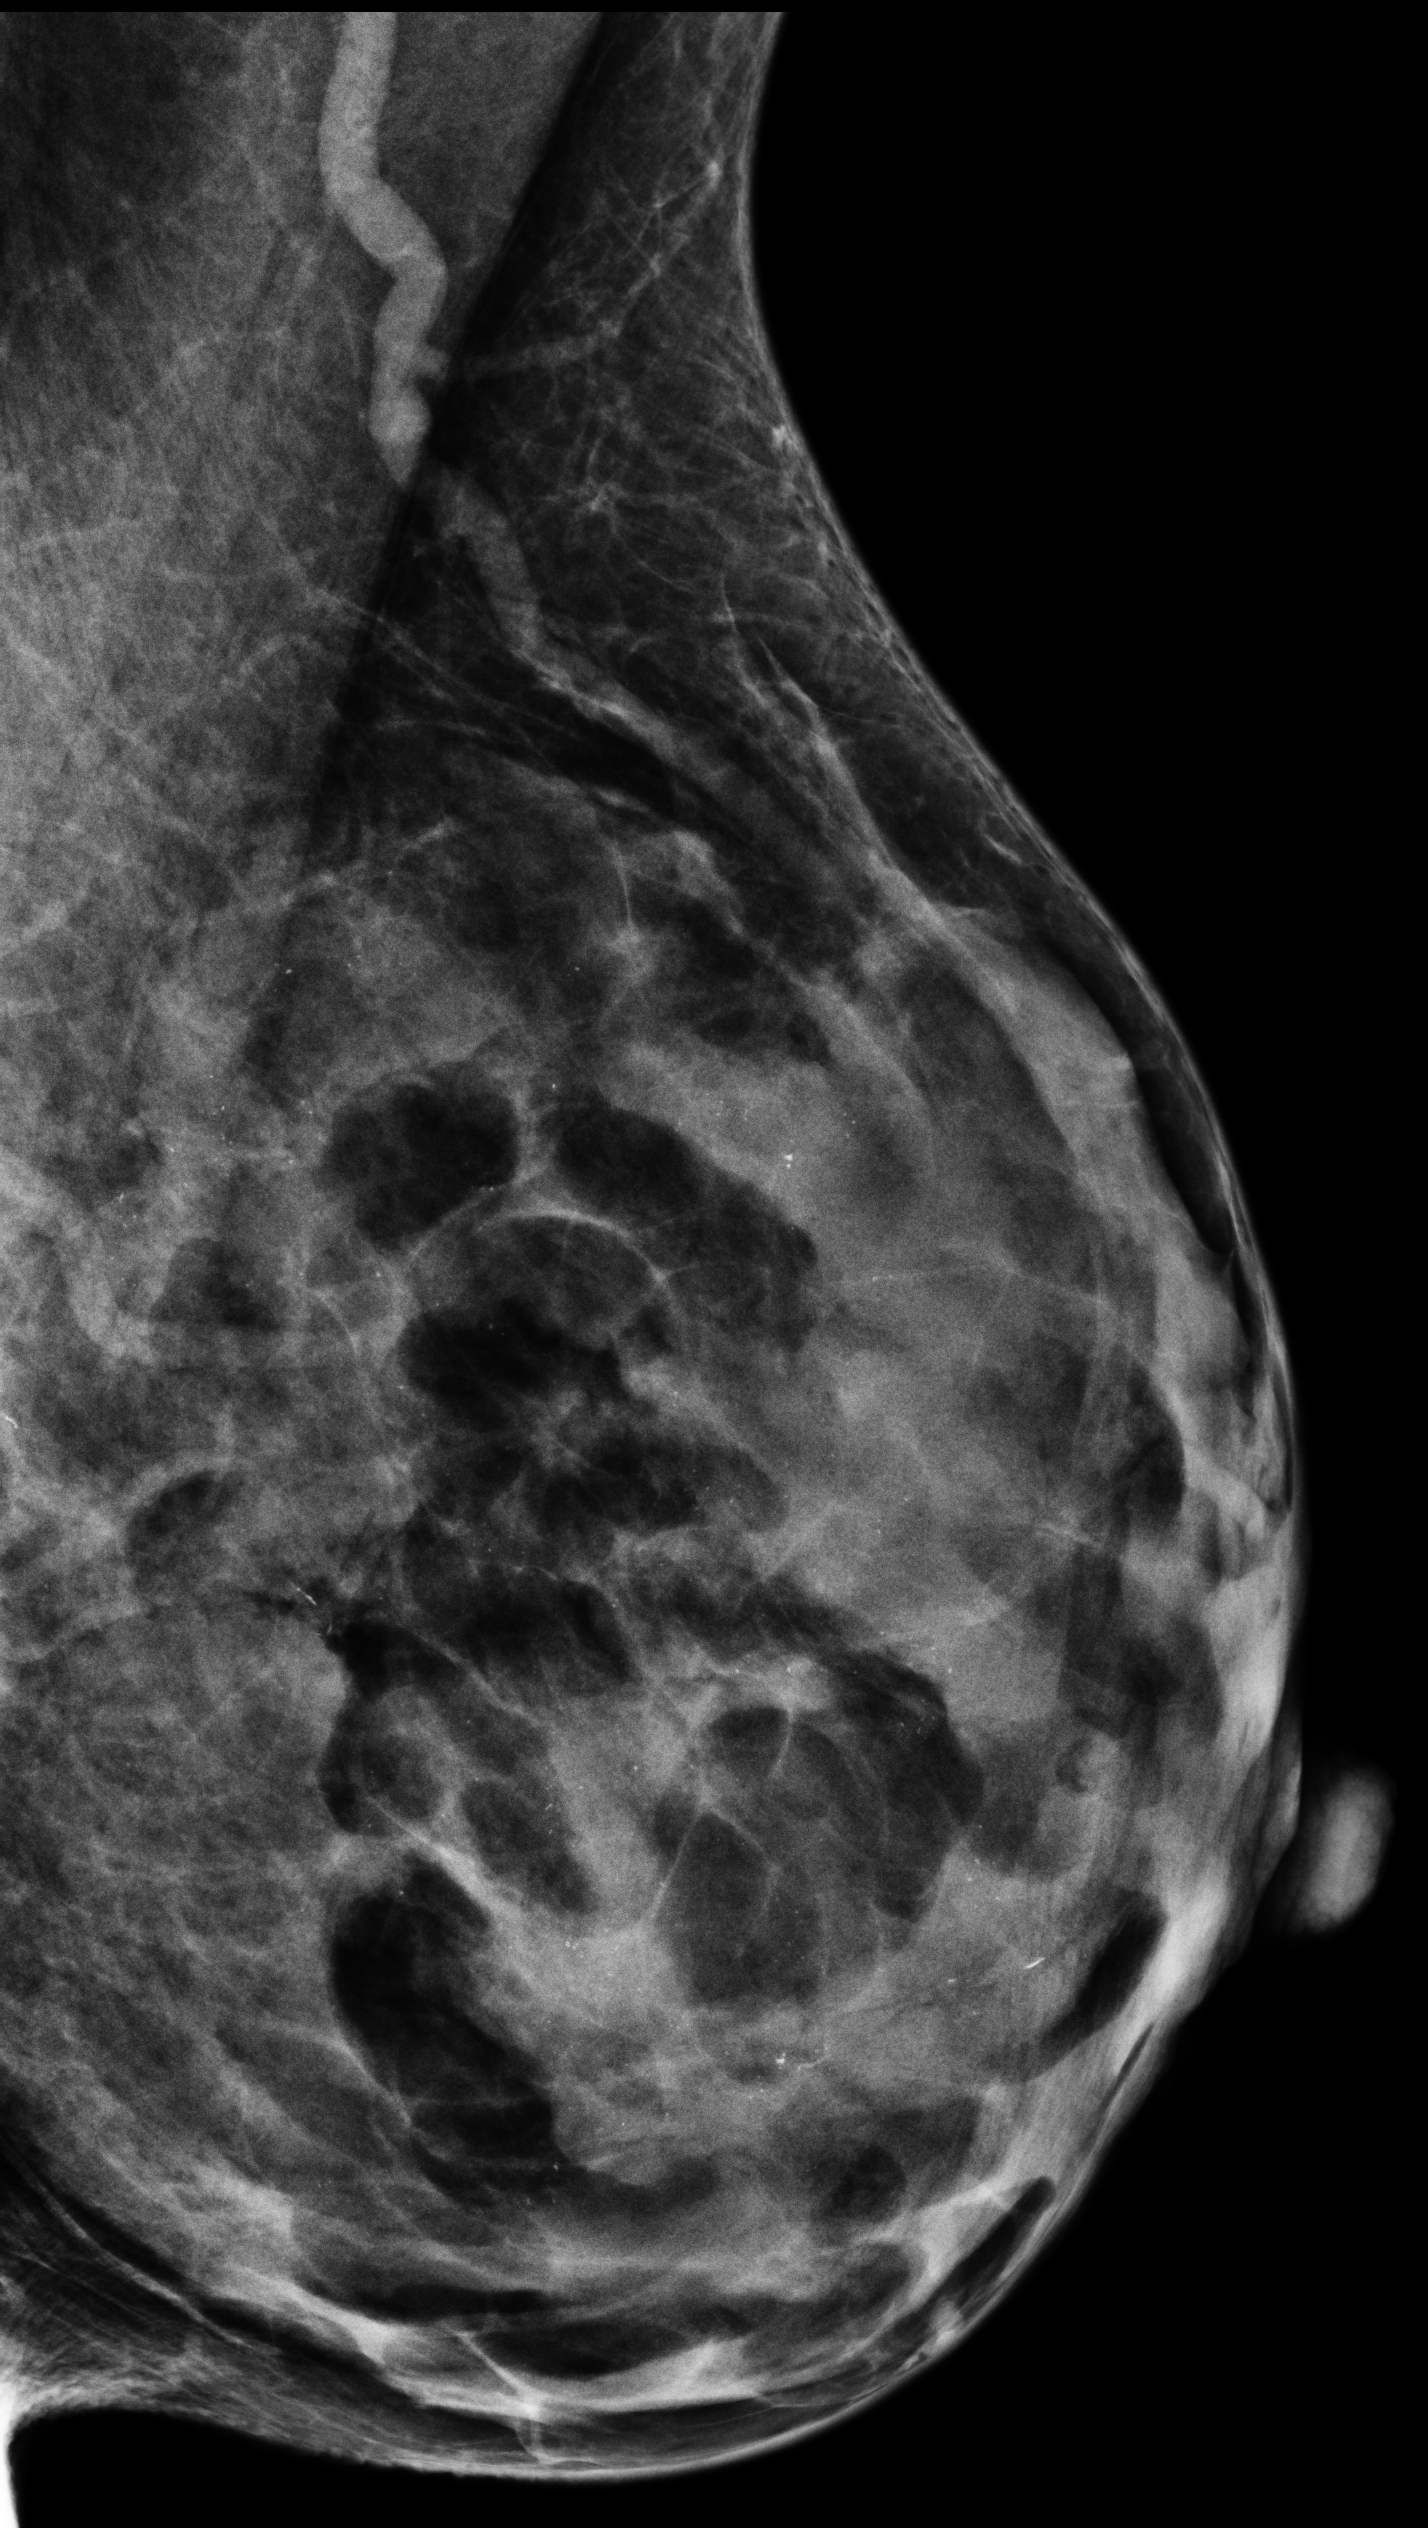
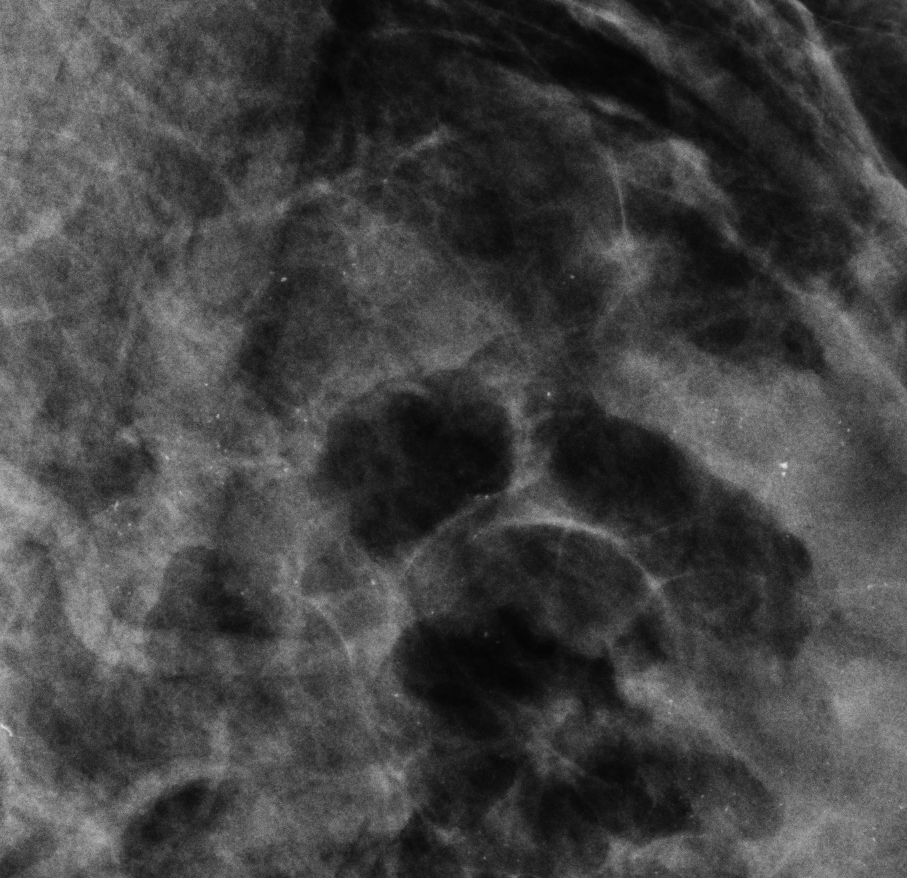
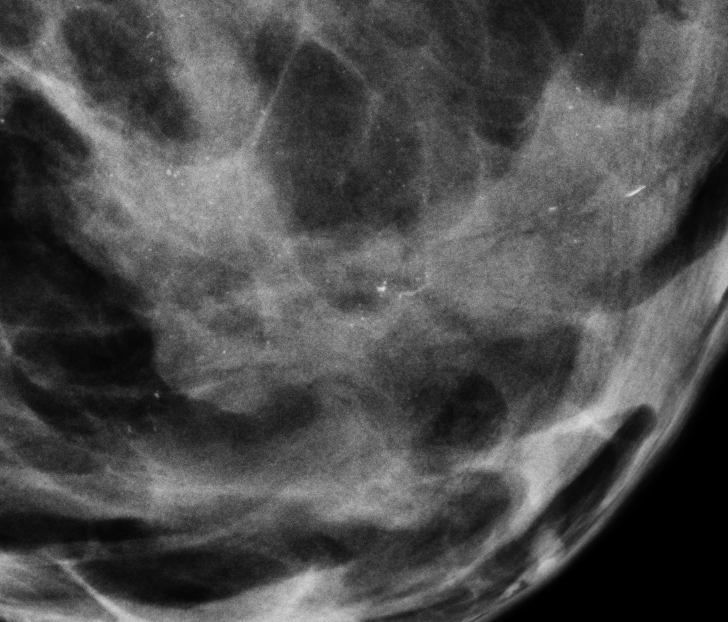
Examination: mammography. Left breast, mediolateral oblique view.
The image comes from a Hologic system.
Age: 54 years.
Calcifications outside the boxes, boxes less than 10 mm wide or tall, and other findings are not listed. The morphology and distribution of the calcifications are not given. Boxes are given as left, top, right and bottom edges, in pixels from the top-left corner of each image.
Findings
In image 1, two boxes mark microcalcifications, at (left=64, top=938, right=374, bottom=1355) and (left=451, top=1803, right=770, bottom=2152).
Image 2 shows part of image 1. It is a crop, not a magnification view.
Marked in image 2: microcalcifications, at (left=59, top=246, right=369, bottom=663).
Image 2 contains the first of the boxes listed for image 1.
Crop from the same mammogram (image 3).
Microcalcifications are marked in image 3 (one box): (left=52, top=31, right=371, bottom=380).
Image 3 contains the second of the boxes listed for image 1.